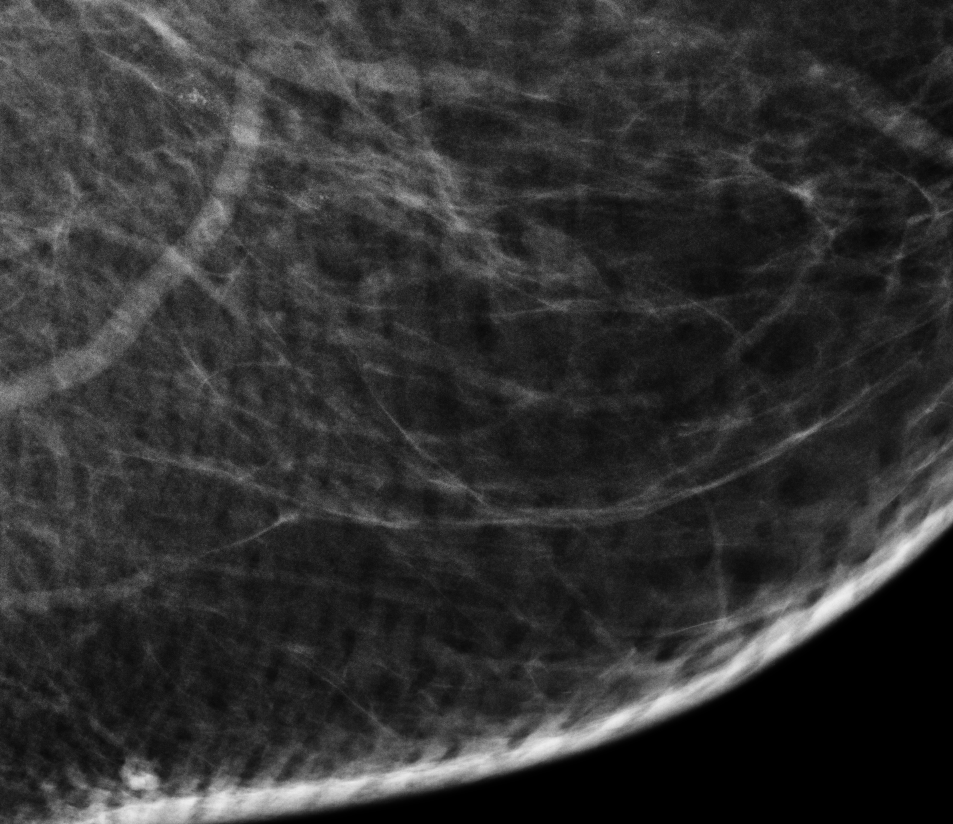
Close-up crop from a mammogram.
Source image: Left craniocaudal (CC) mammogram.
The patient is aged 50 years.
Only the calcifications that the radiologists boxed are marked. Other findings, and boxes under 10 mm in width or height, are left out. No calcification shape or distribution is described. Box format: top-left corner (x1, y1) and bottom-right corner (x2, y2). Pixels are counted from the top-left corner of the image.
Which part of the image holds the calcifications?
In the image, one box marks microcalcifications, at (x1=152, y1=48, x2=345, y2=217).